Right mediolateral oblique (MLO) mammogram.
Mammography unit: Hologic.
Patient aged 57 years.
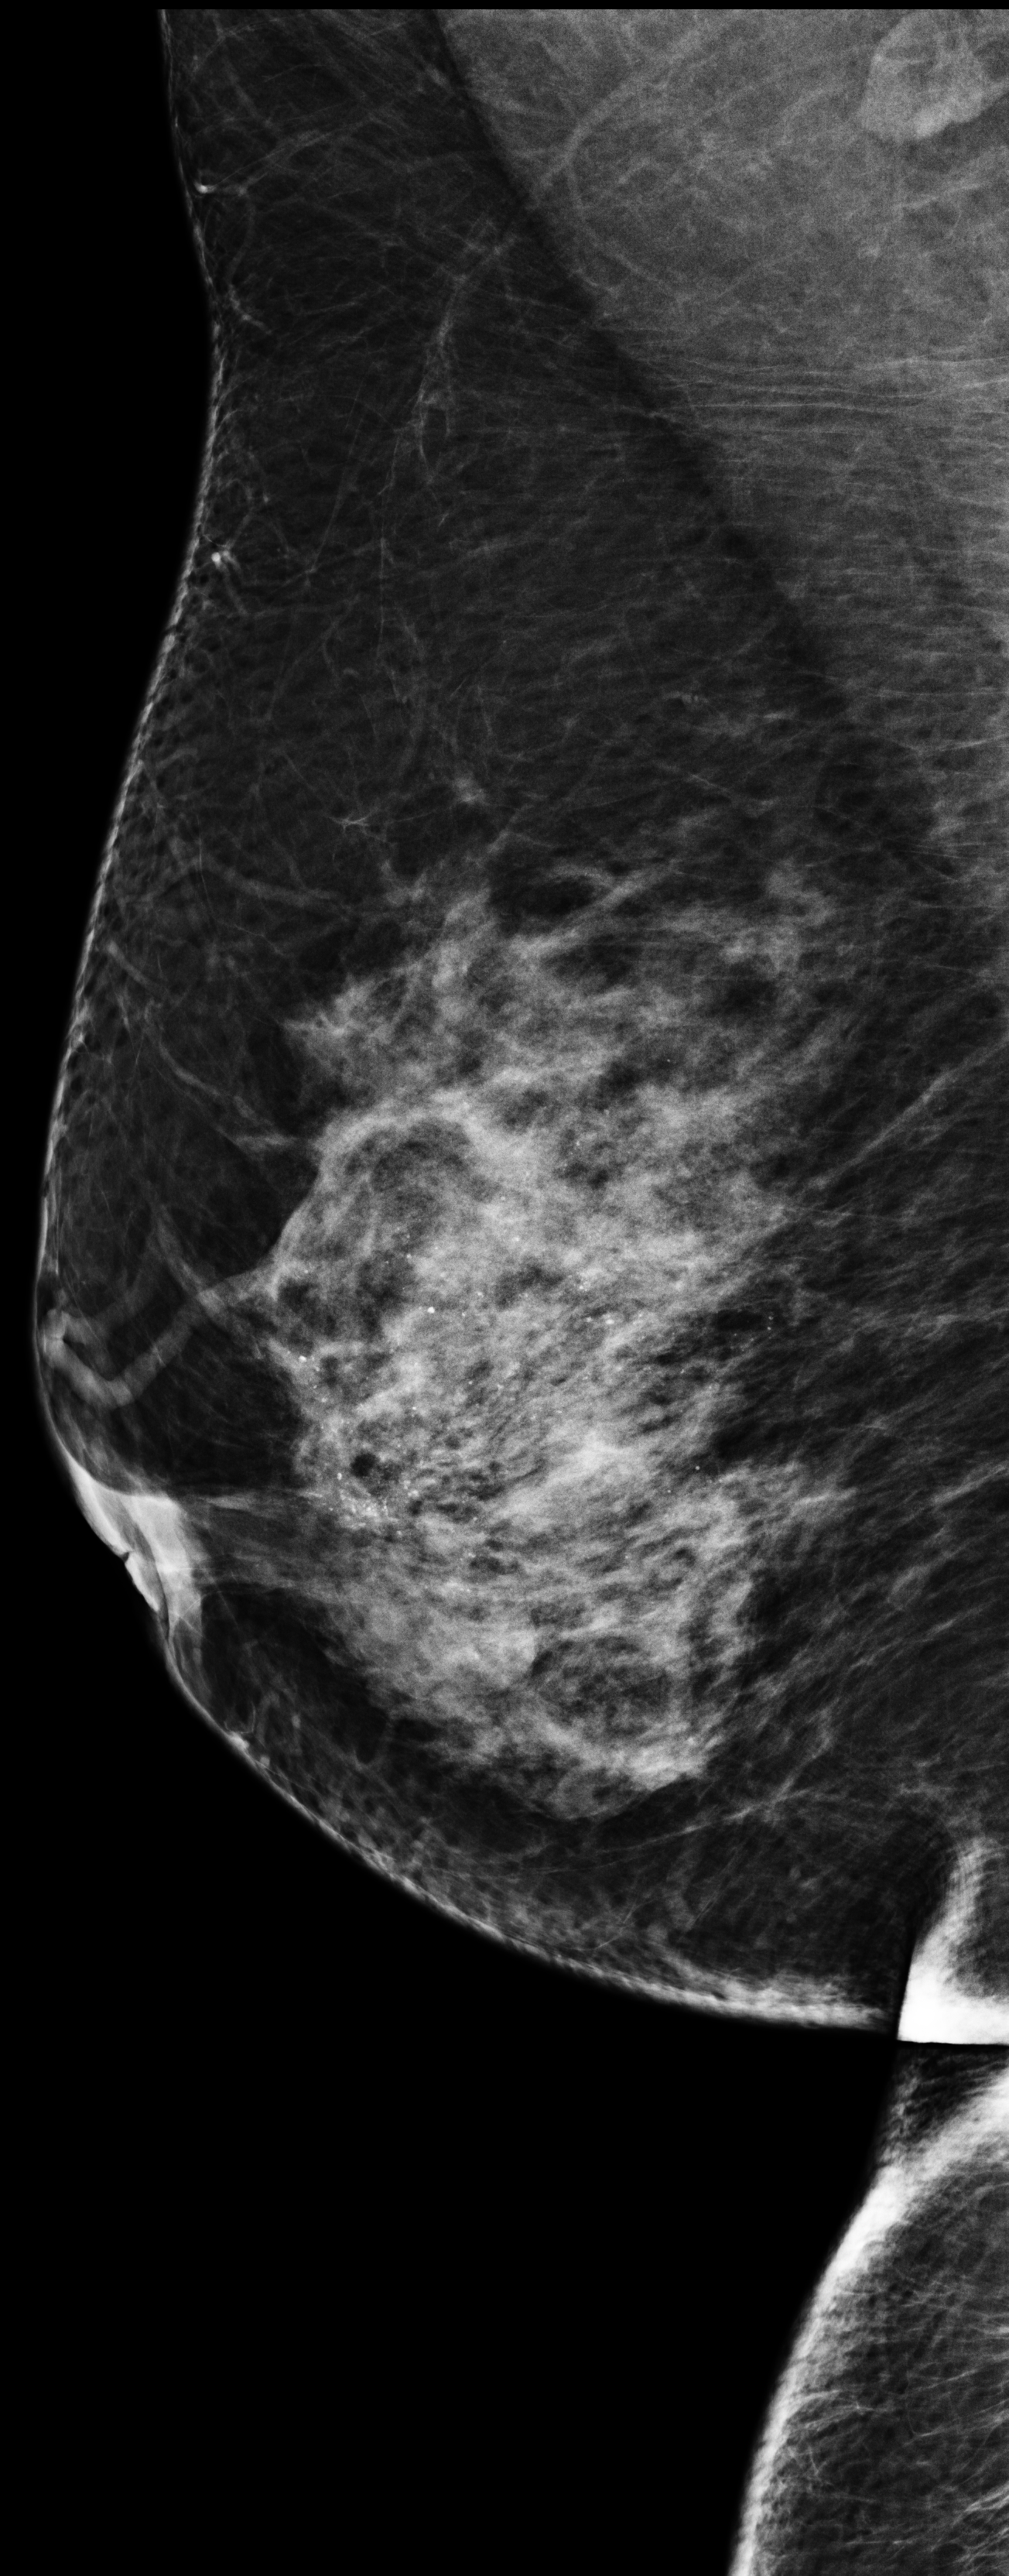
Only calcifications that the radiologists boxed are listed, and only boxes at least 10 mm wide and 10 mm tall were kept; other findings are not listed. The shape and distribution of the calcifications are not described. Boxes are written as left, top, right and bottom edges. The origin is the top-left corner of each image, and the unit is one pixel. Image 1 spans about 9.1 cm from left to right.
In image 1, one box marks calcifications, at {"left": 279, "top": 1326, "right": 568, "bottom": 1554}.
The box measures about 26 x 21 mm (width x height).
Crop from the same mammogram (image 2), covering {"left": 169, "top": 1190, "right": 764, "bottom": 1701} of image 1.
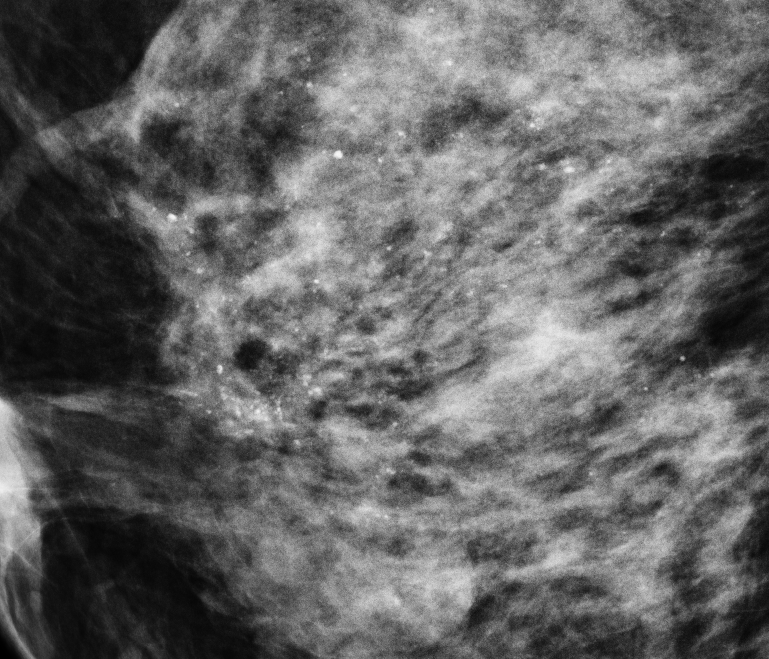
Within this crop (image 2) the box around the marked calcifications lies at {"left": 142, "top": 175, "right": 515, "bottom": 470}.